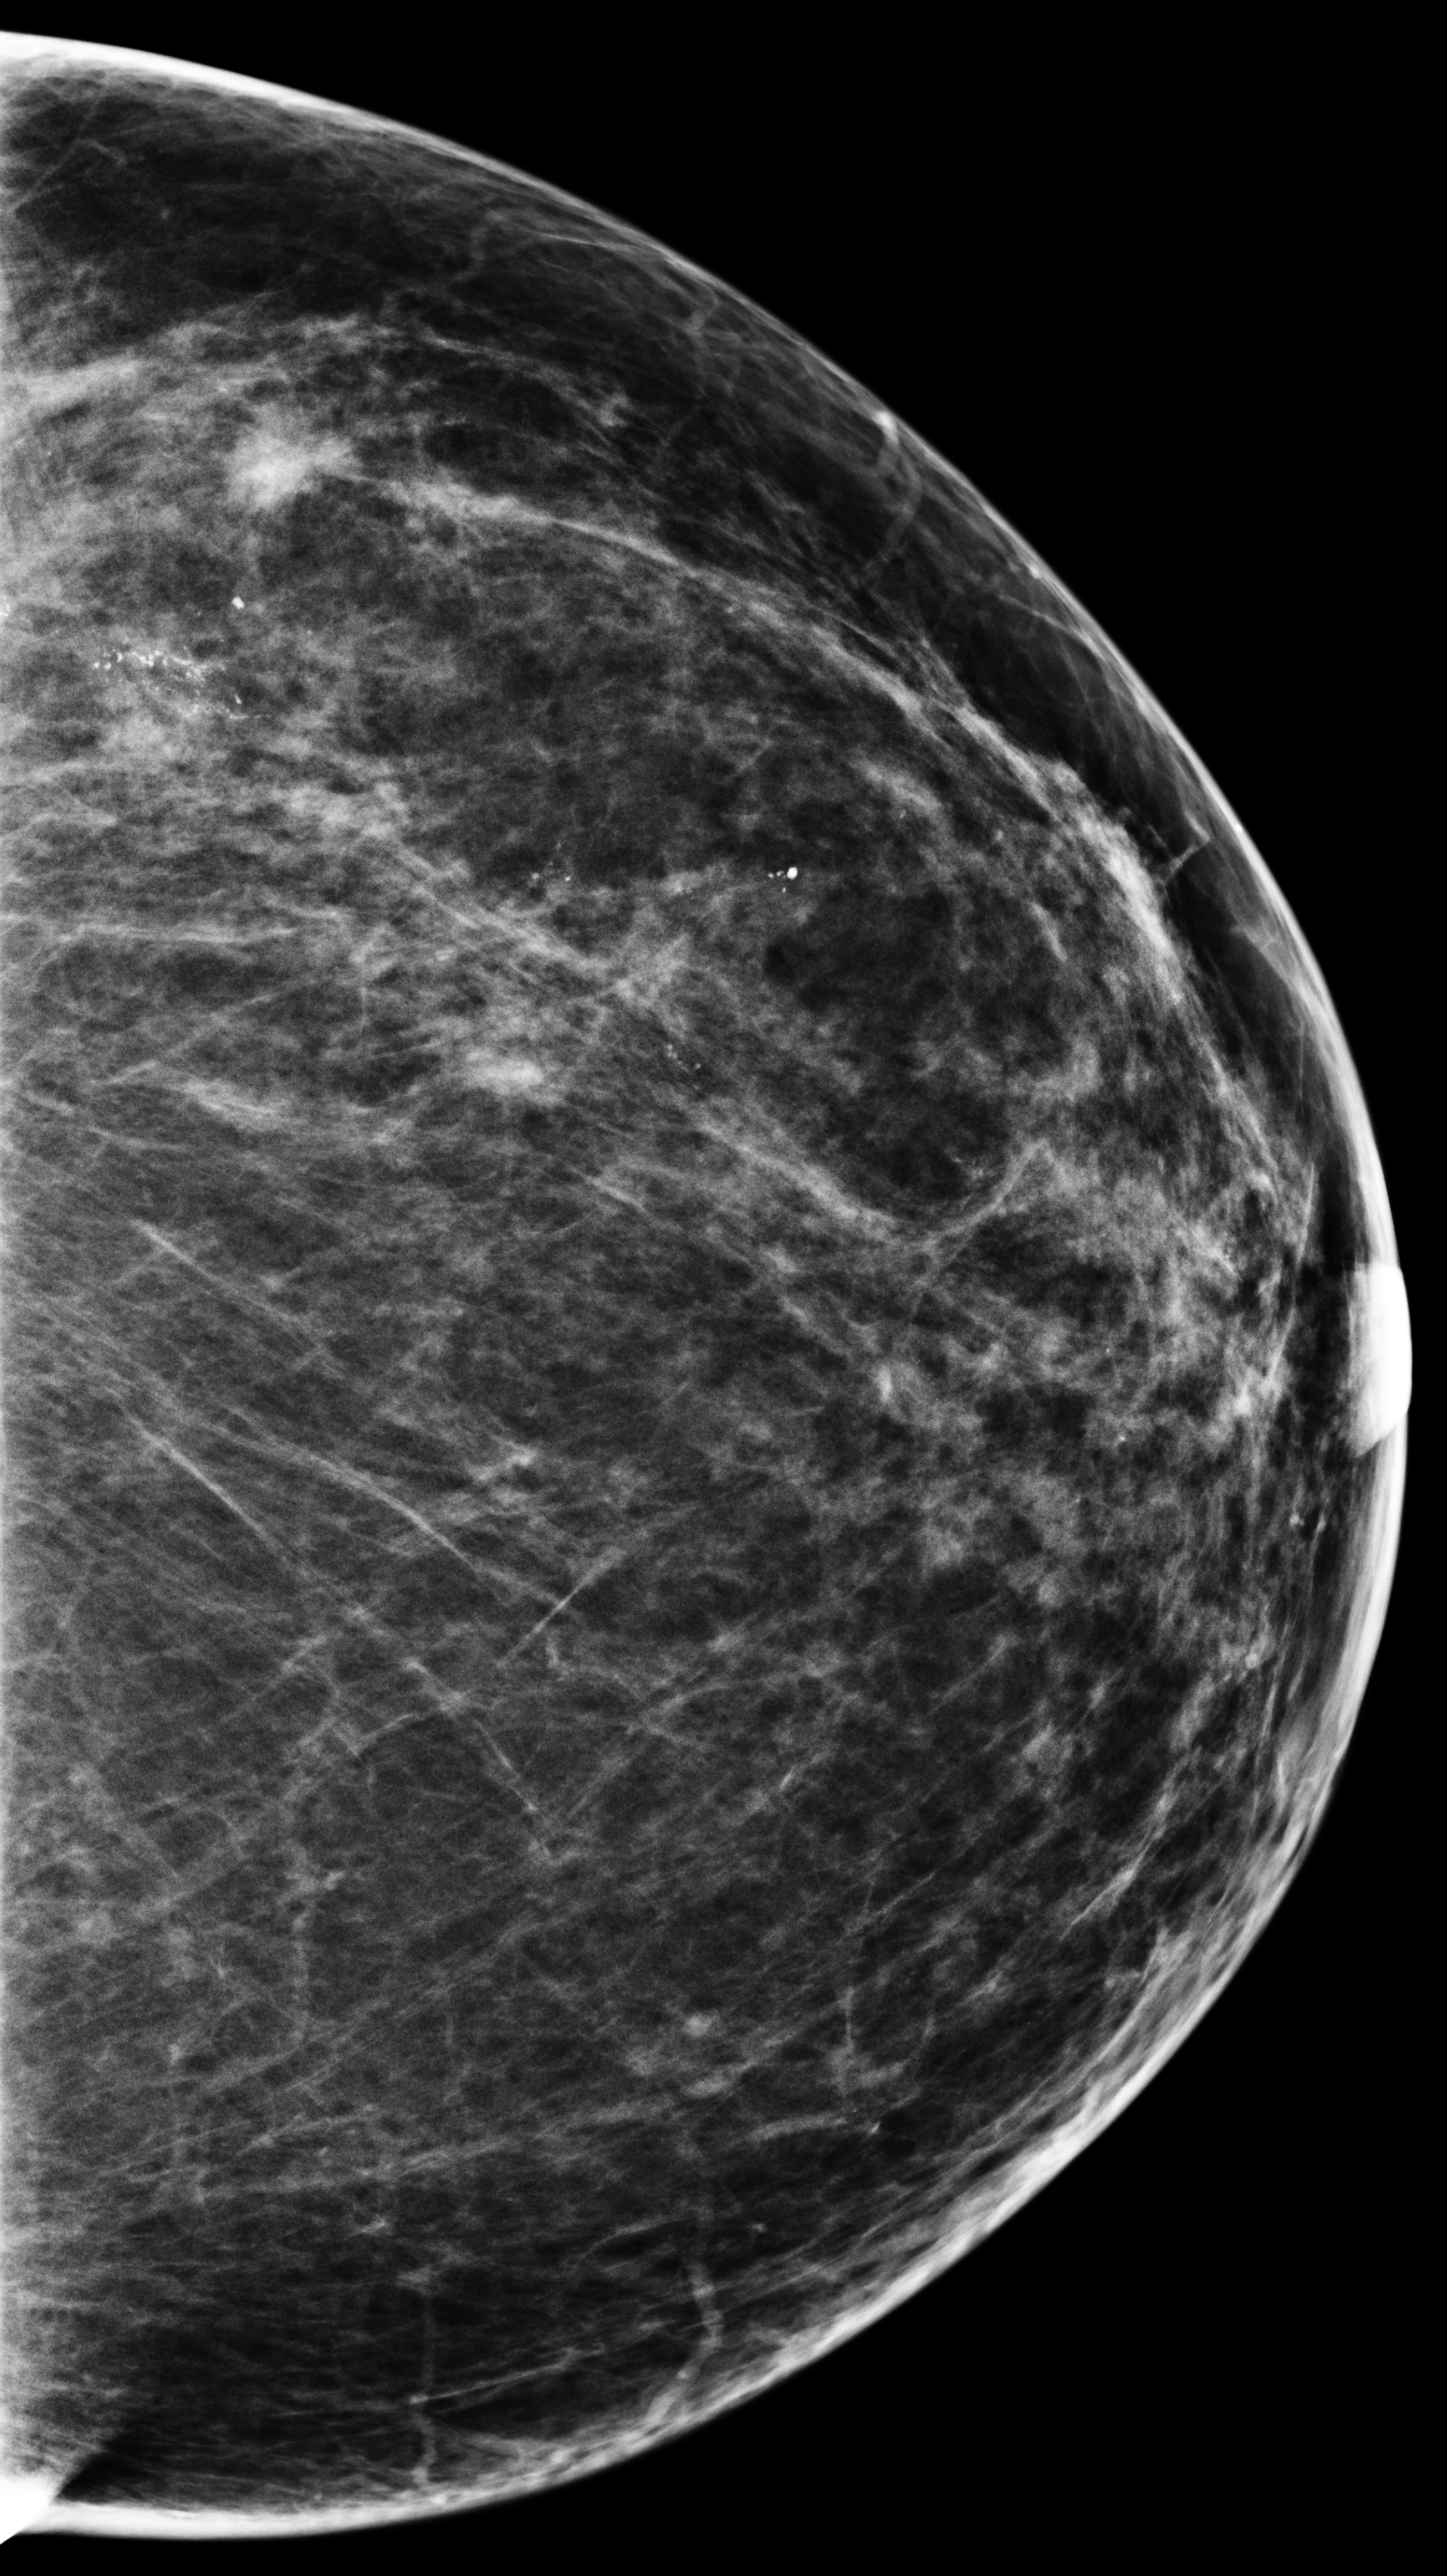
Examination: mammography. Left breast, craniocaudal (CC) view.
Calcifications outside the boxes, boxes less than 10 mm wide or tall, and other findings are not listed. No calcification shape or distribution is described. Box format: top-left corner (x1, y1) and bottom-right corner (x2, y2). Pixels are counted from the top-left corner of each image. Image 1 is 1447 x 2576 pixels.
Marked calcifications in image 1: (x1=75, y1=582, x2=276, y2=773); (x1=500, y1=819, x2=785, y2=1078)
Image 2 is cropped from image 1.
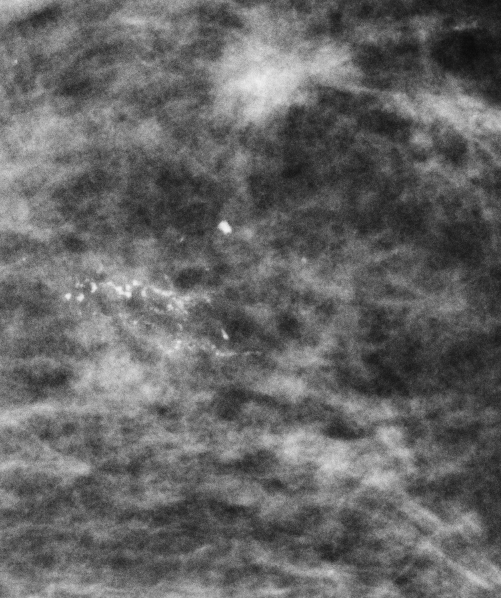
Marked calcifications in image 2: (x1=44, y1=204, x2=267, y2=416)
Image 2 contains the first of the boxes listed for image 1.
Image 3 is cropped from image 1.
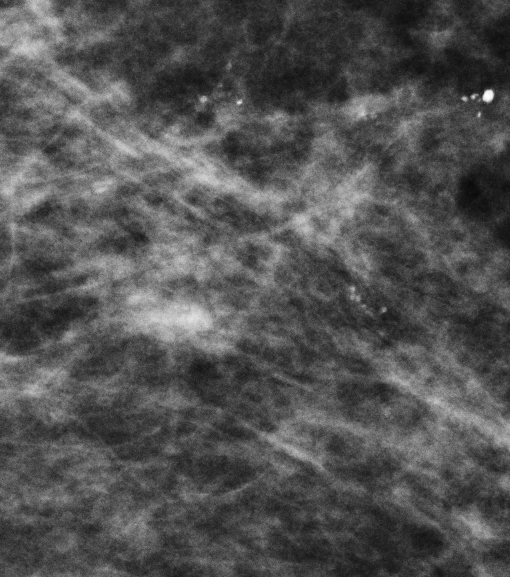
Marked calcifications in image 3: (x1=164, y1=36, x2=480, y2=323)
Image 3 contains the second of the boxes listed for image 1.